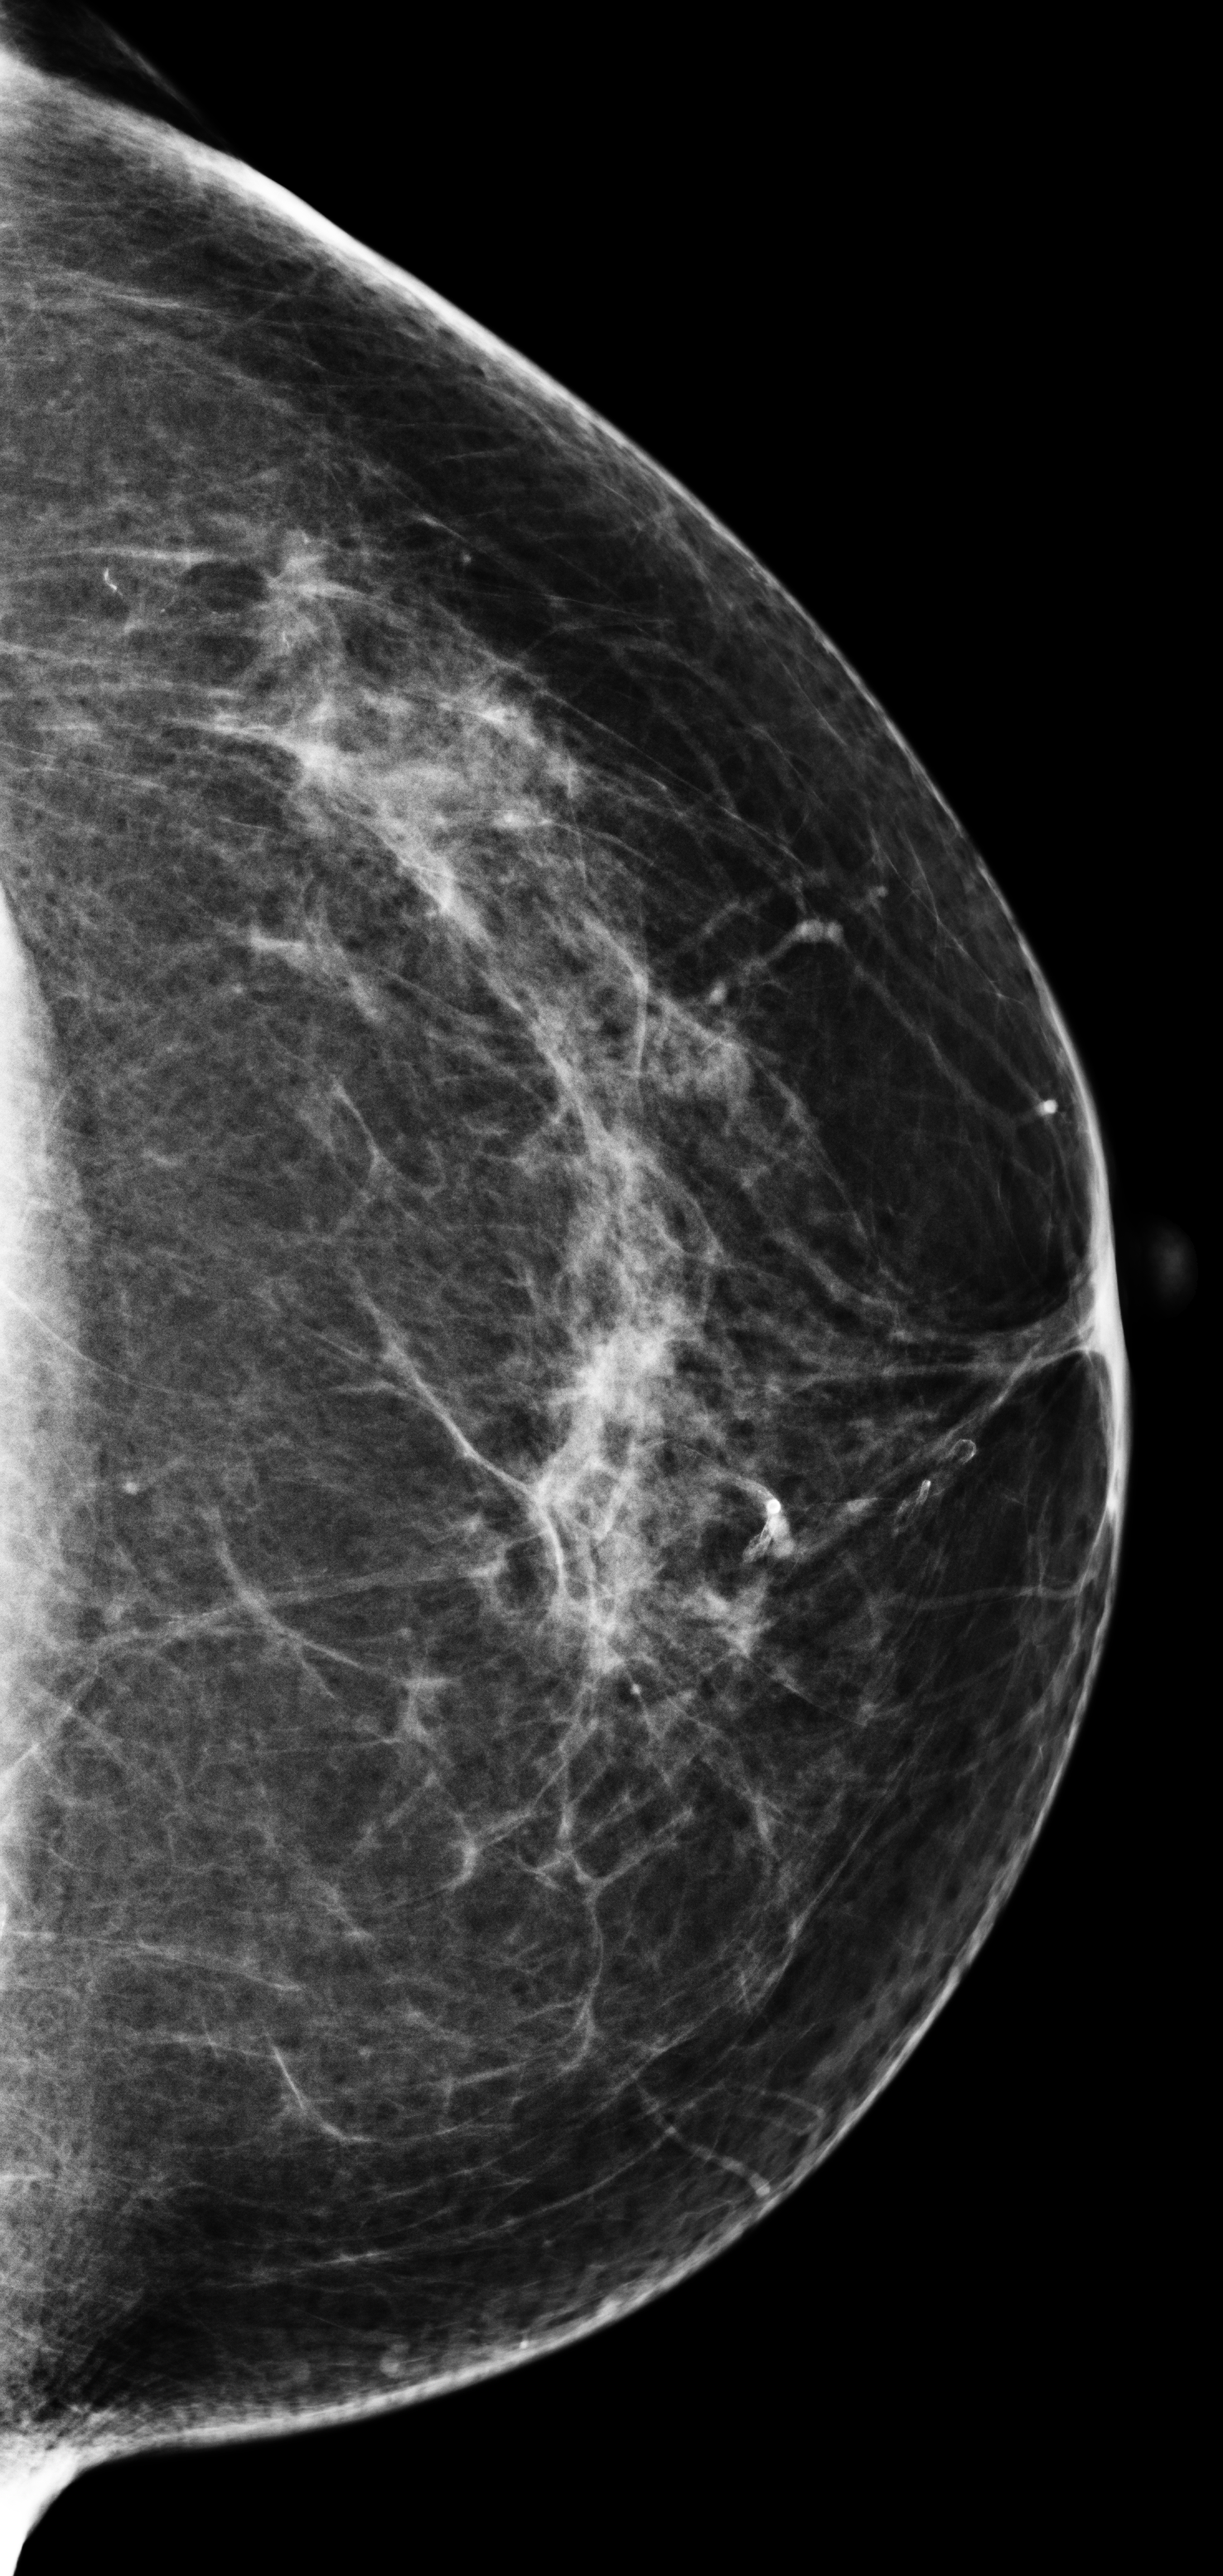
Examination: mammography. Left breast, CC view.
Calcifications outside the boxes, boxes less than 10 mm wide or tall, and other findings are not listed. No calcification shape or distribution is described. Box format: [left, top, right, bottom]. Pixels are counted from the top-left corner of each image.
Calcifications are marked in image 1 (one box): [94, 536, 394, 674].
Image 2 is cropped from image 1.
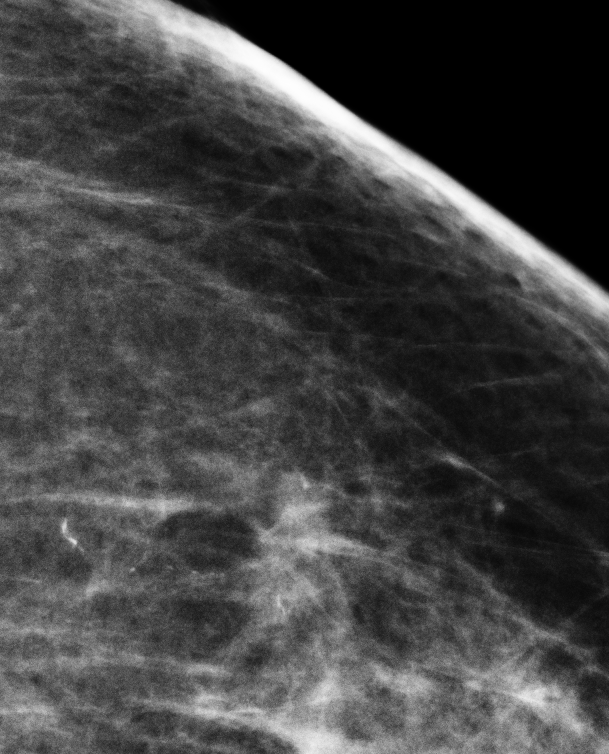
Within this crop (image 2) the box around the marked calcifications lies at [50, 480, 412, 646].